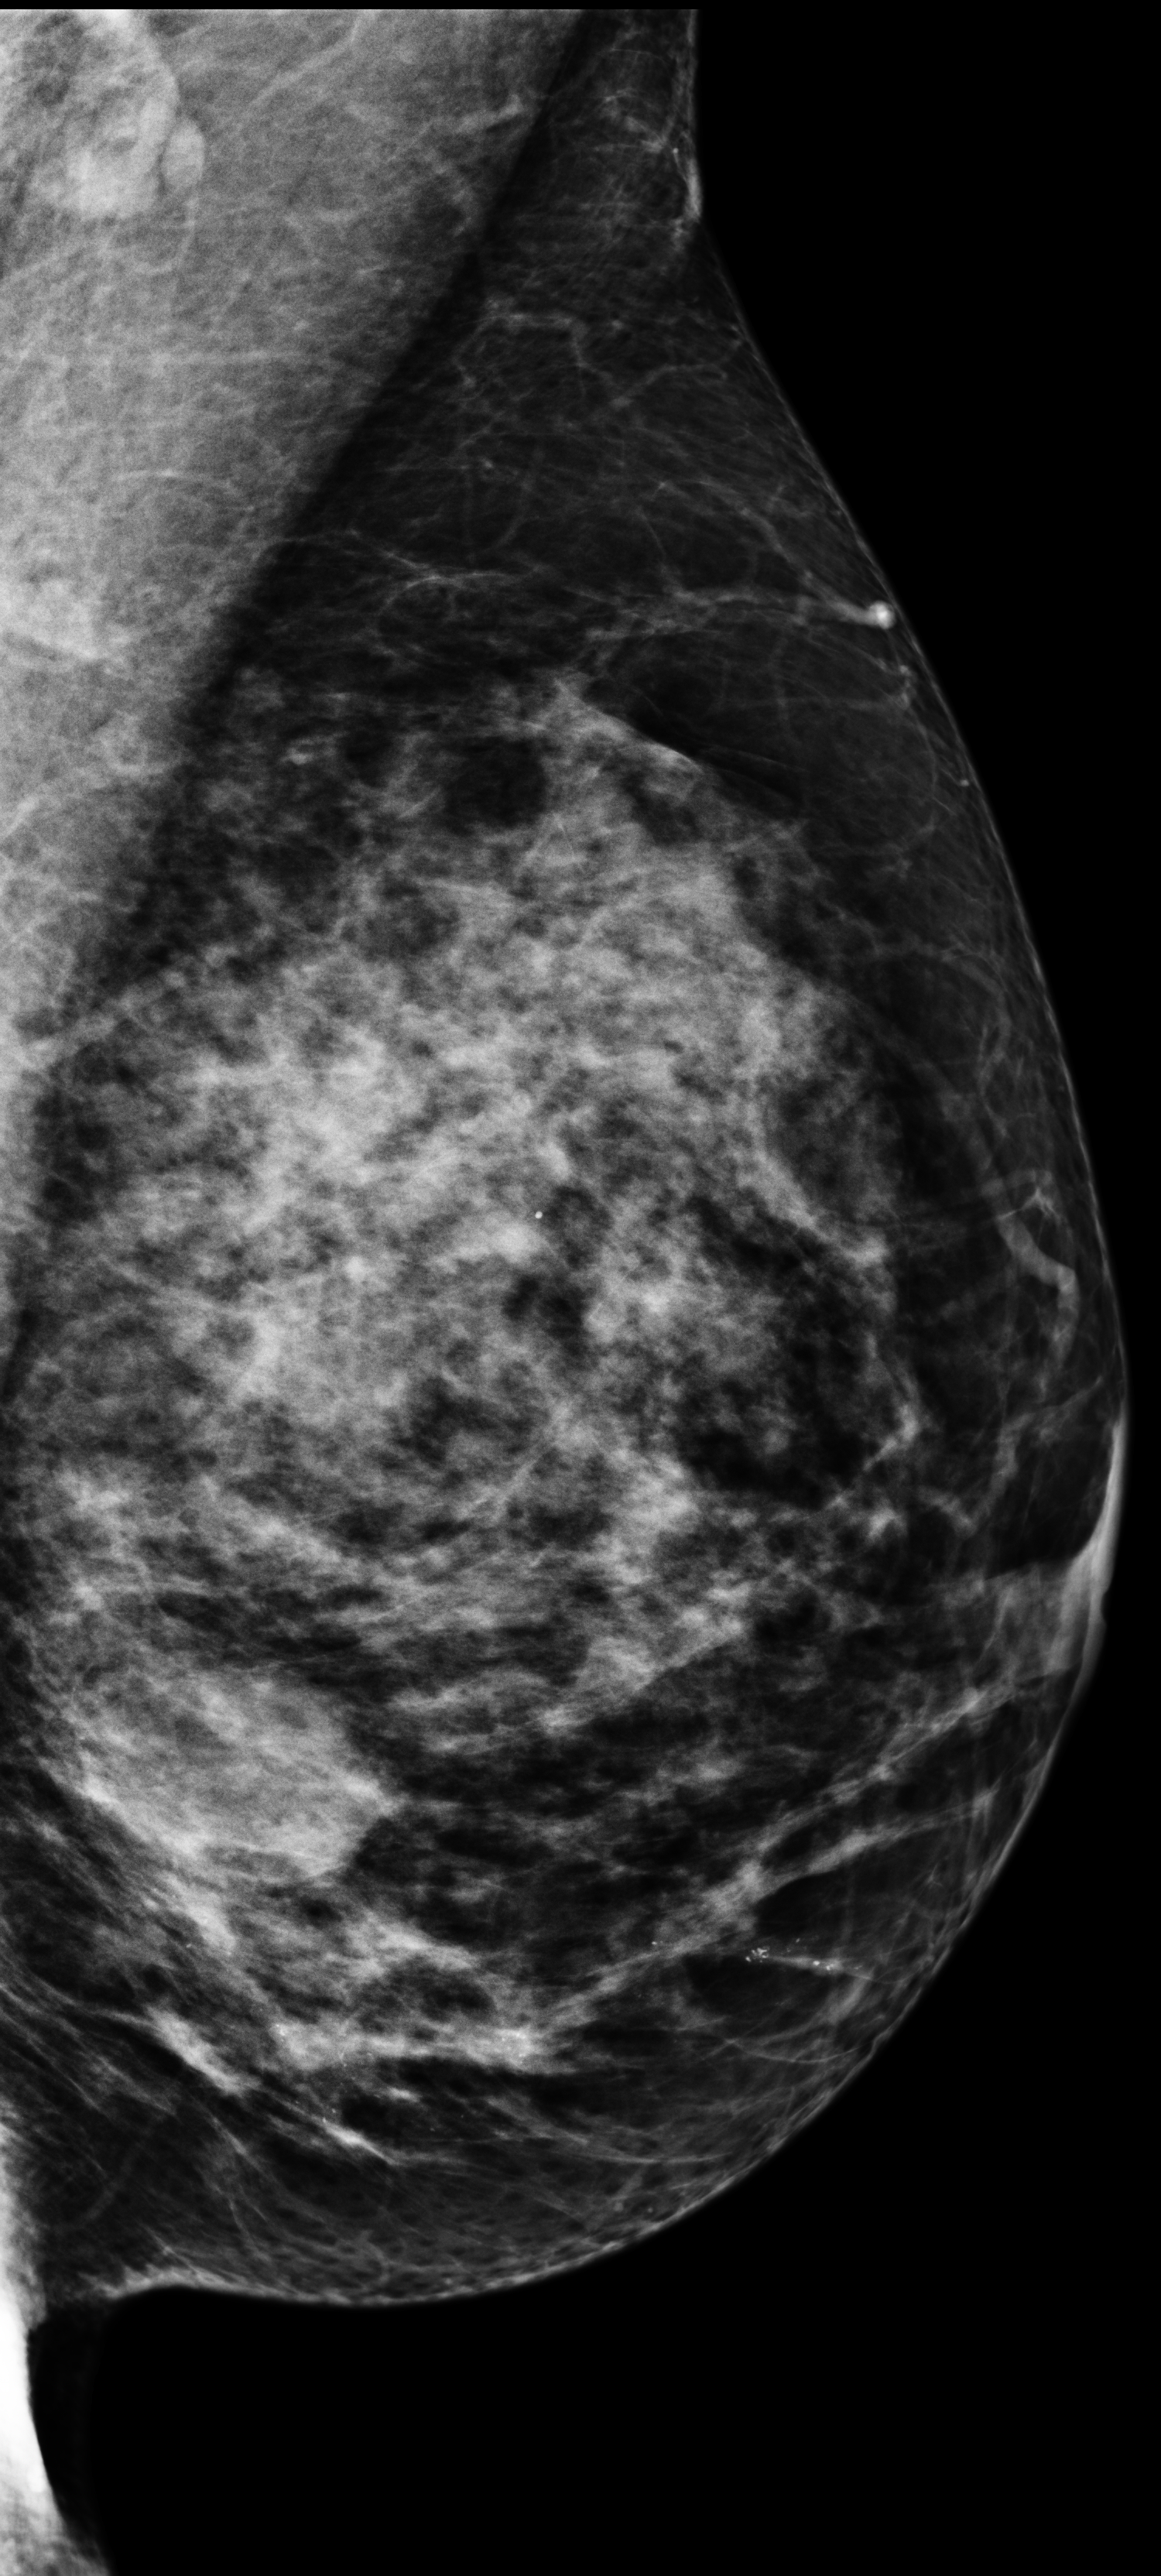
MLO view, left breast, digital mammogram.
The image comes from a Hologic system.
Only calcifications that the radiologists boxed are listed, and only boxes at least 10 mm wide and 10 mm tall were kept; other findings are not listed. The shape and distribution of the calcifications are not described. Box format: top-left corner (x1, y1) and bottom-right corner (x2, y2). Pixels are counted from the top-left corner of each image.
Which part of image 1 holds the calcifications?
The radiologists marked calcifications in image 1: (x1=164, y1=1896, x2=923, y2=2133).
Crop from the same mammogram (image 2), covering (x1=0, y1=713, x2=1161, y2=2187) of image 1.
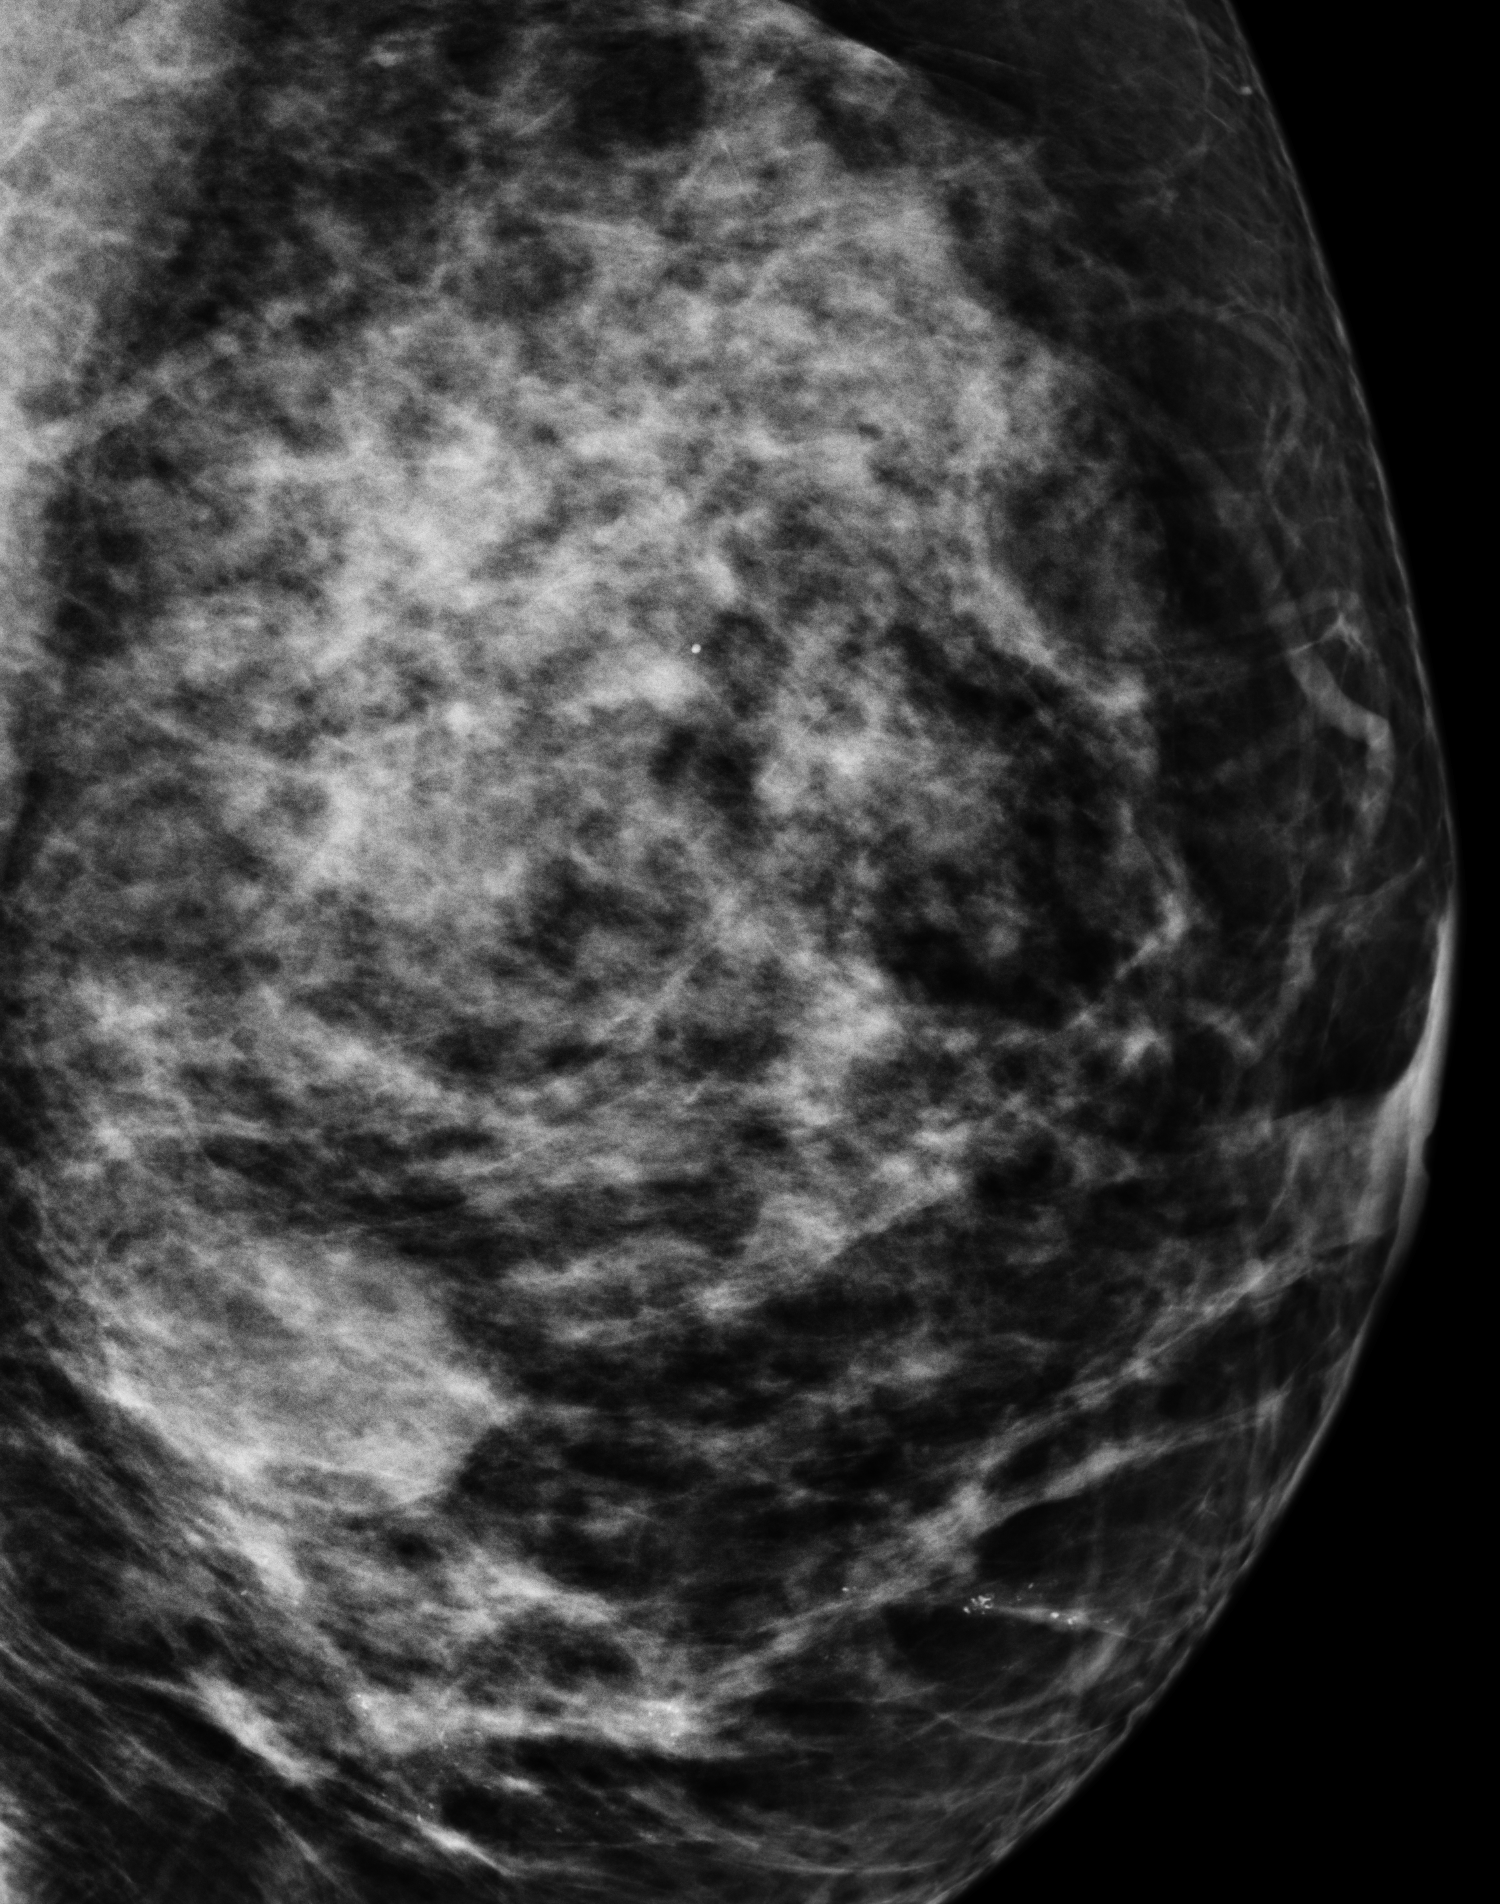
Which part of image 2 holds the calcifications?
Calcifications are marked in image 2 (one box): (x1=212, y1=1529, x2=1193, y2=1835).